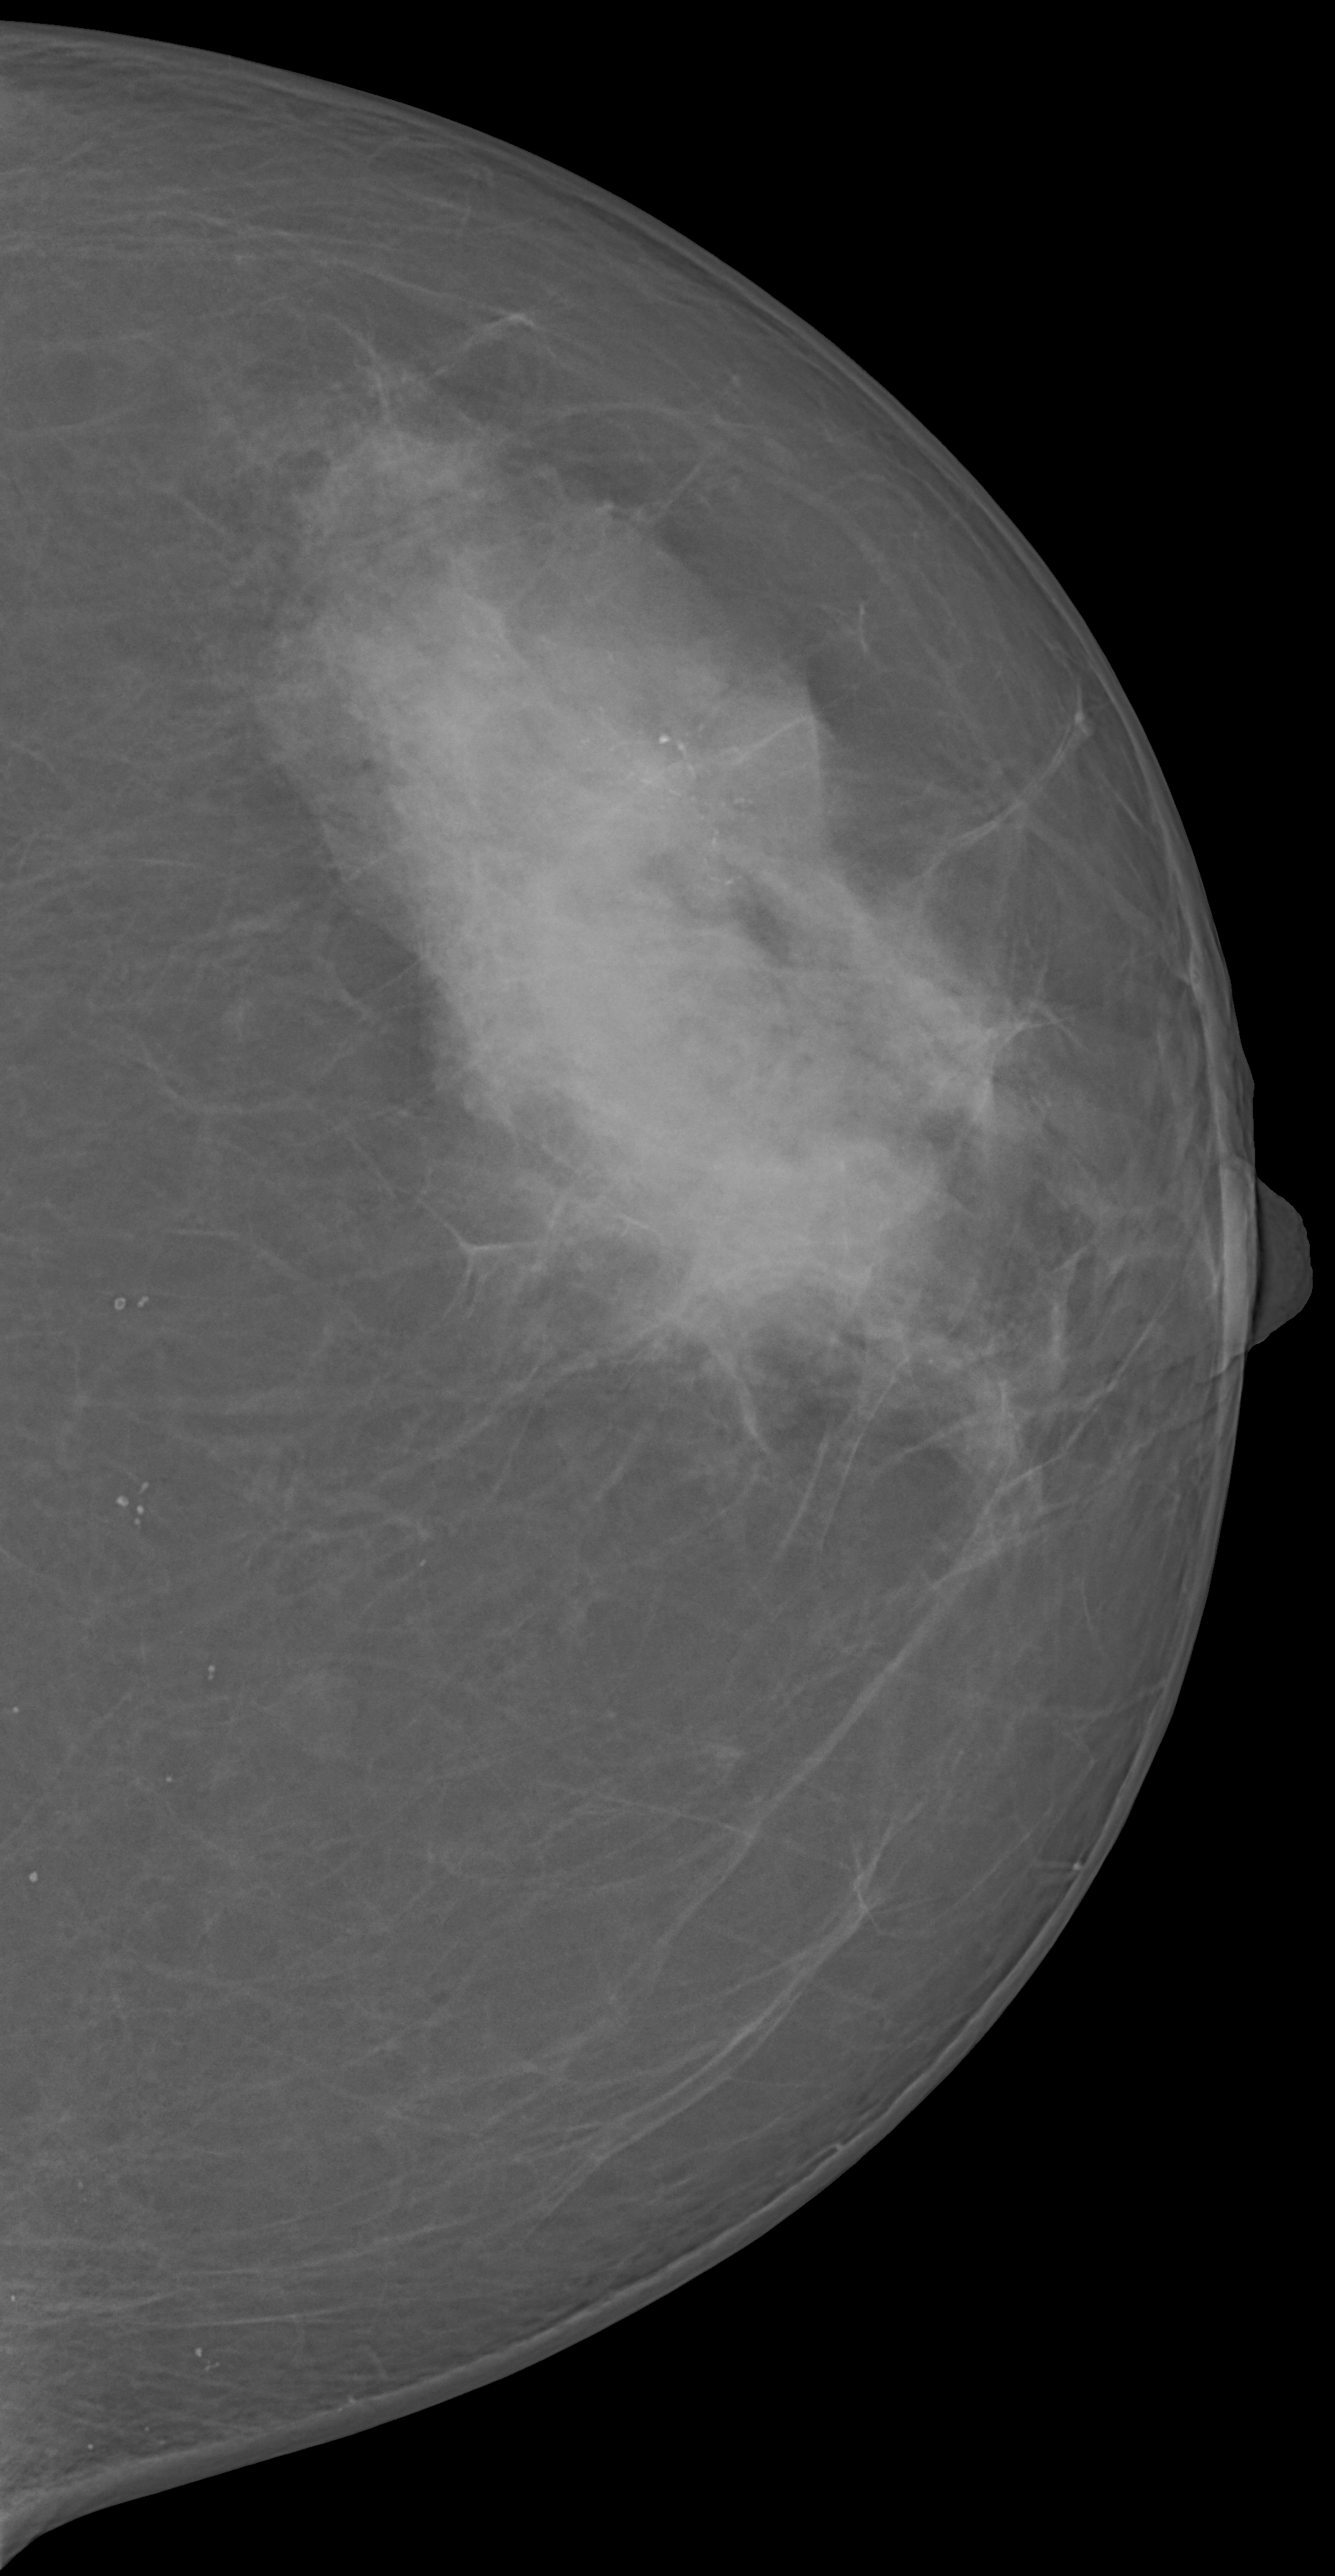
Left craniocaudal mammogram.
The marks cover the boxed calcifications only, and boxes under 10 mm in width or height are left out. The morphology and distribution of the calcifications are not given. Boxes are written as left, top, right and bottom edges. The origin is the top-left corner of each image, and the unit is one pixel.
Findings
Microcalcifications are marked in image 1 (one box): (left=568, top=636, right=763, bottom=902).
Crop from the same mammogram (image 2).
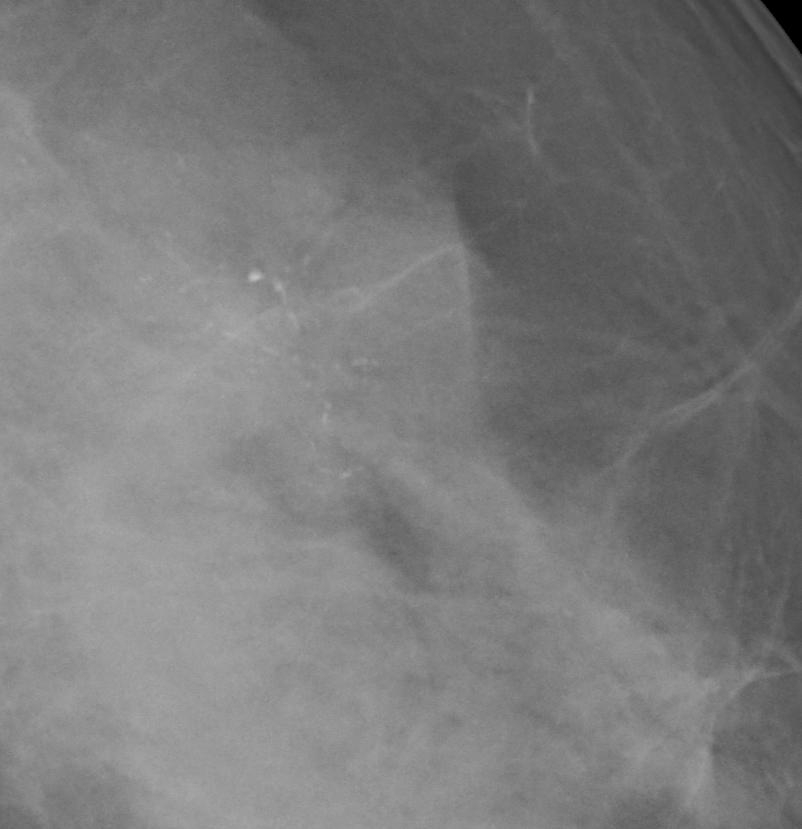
In image 2, the box around the marked calcifications lies at (left=122, top=133, right=393, bottom=503).